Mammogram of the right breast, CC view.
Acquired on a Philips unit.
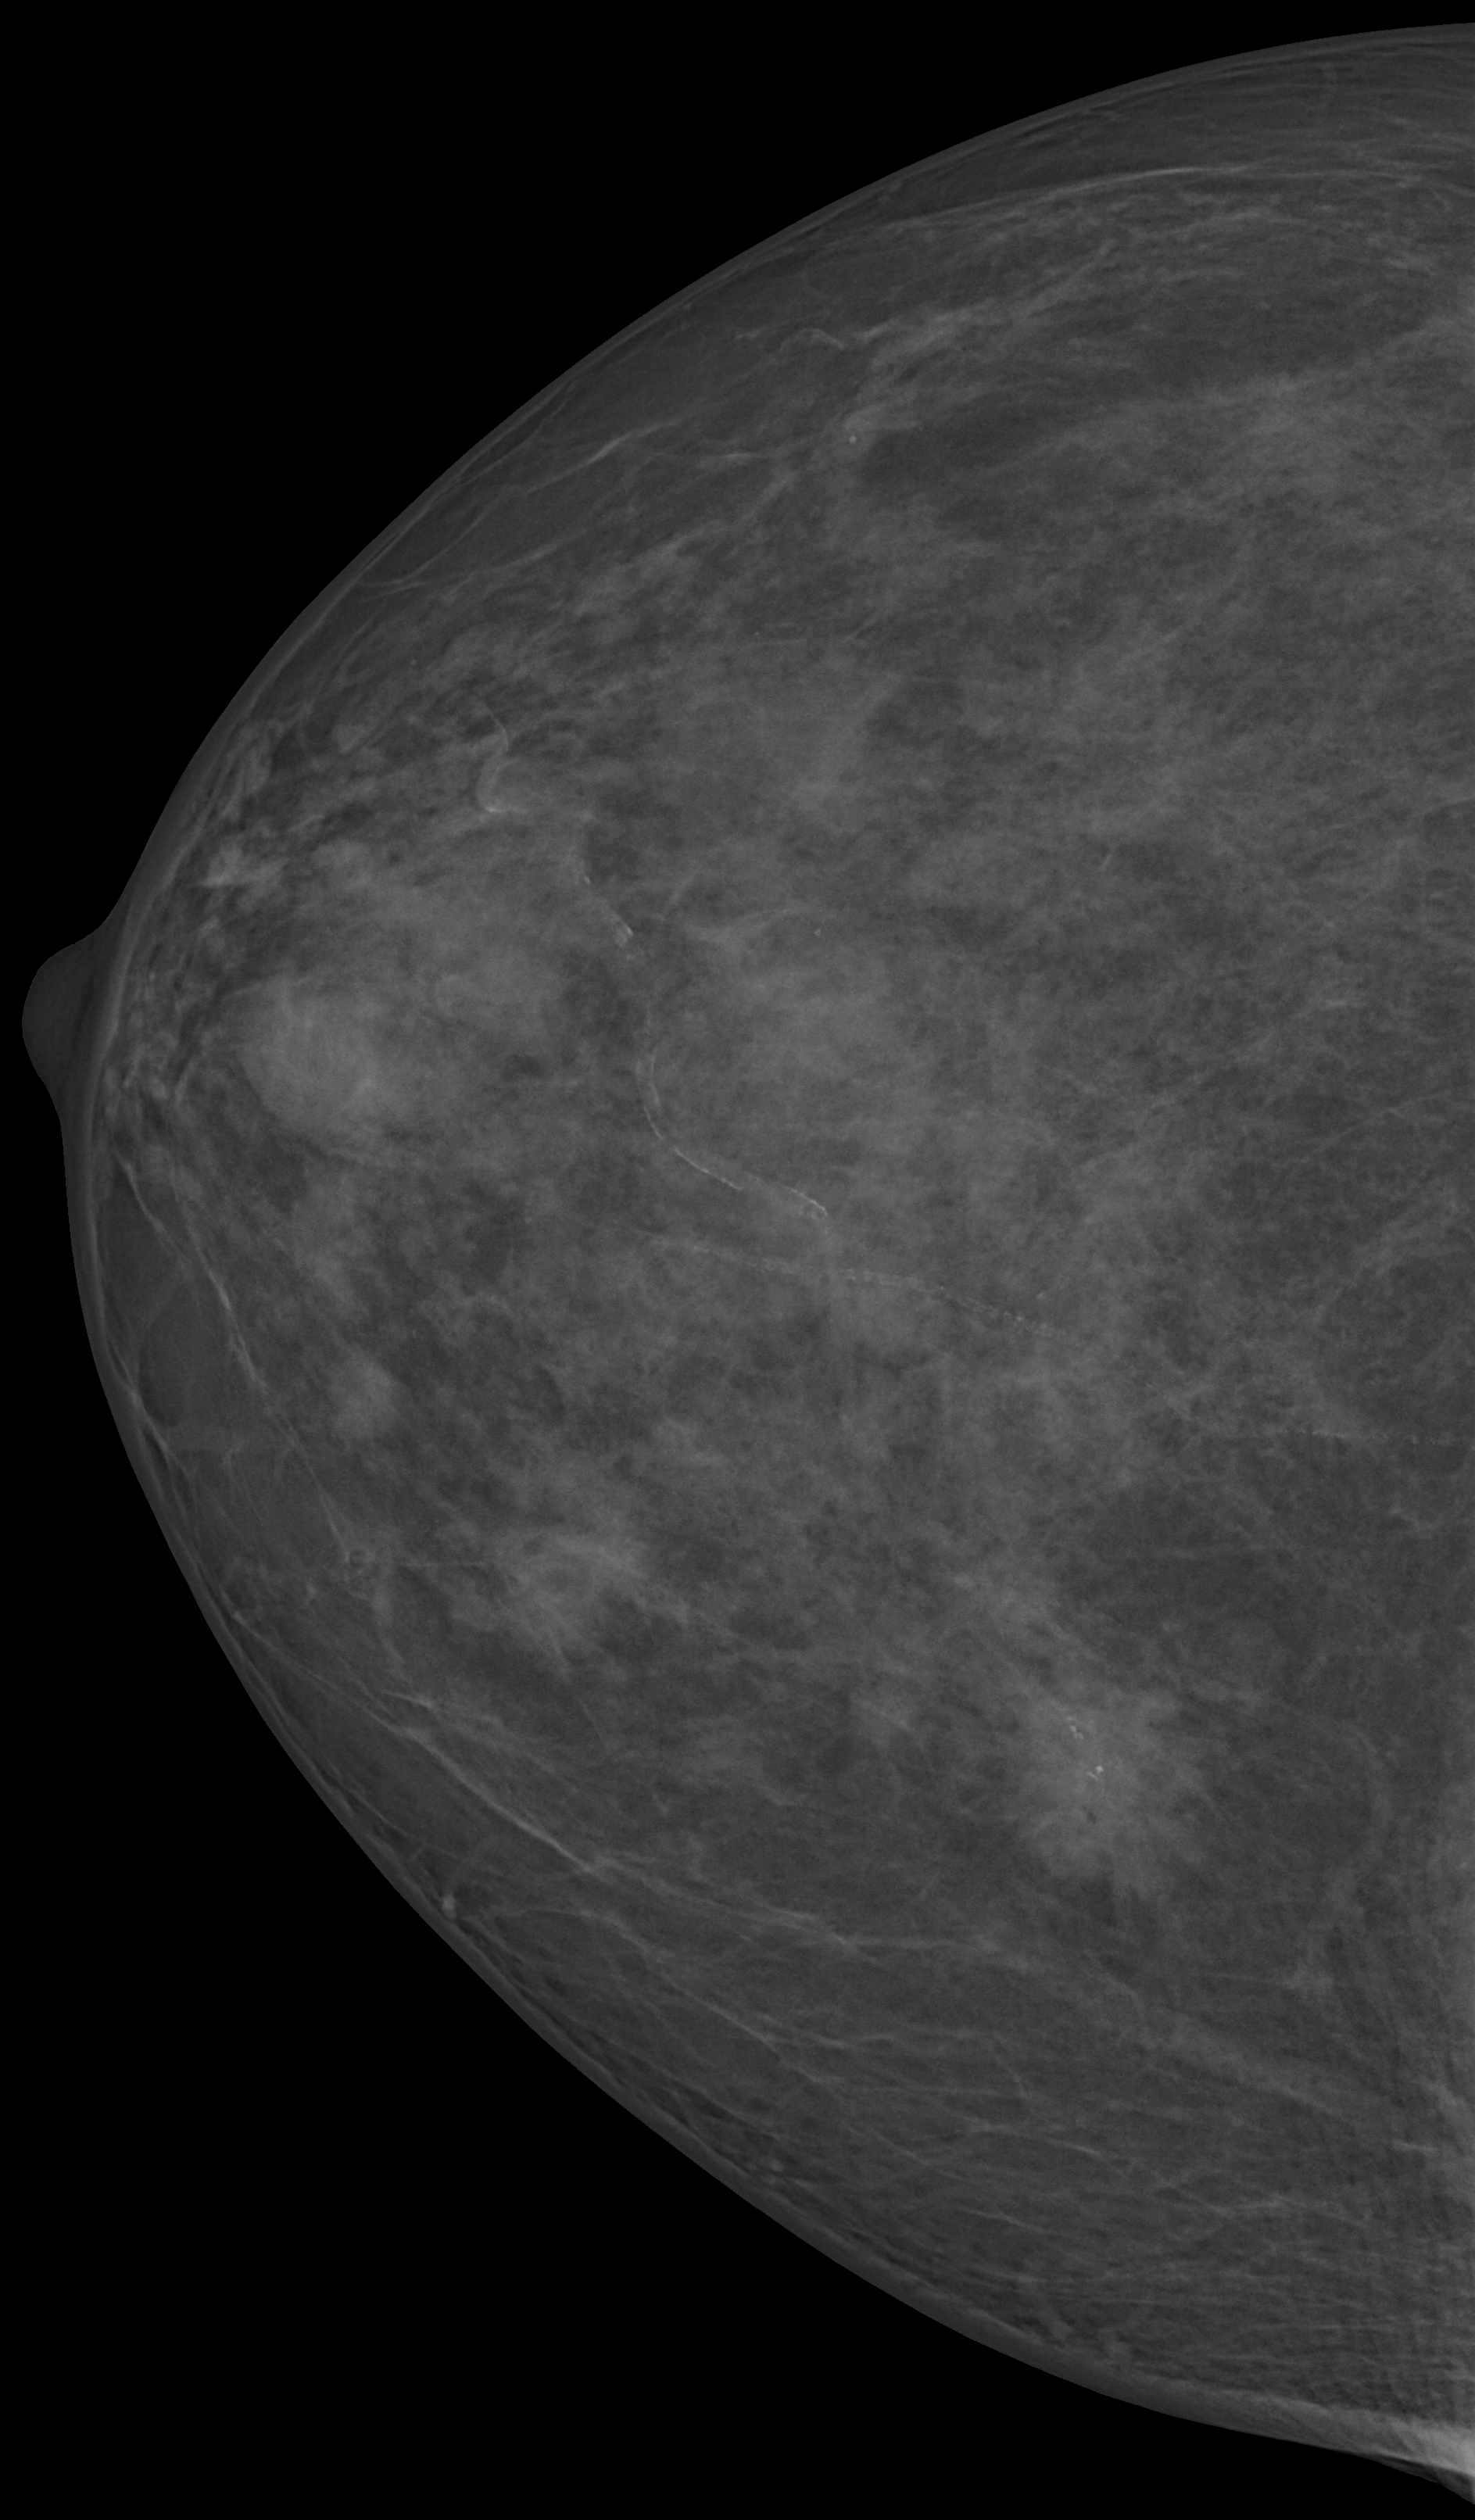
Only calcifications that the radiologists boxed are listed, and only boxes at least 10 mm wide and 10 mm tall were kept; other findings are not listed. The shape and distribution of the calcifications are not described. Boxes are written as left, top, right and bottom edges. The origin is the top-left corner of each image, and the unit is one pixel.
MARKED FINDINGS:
Marked in image 1: calcifications, at (left=1001, top=1670, right=1230, bottom=1910).
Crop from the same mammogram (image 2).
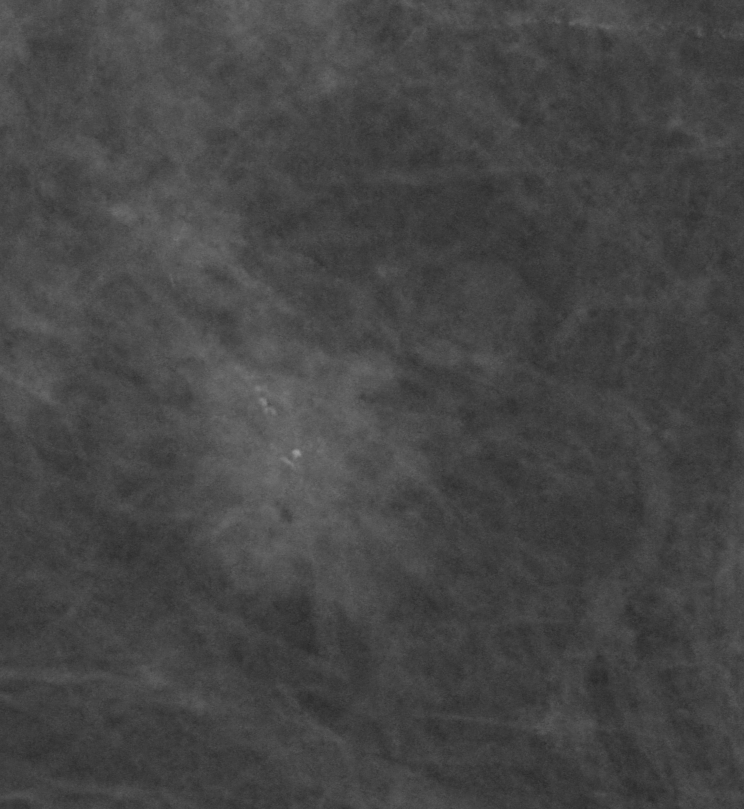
In image 2, one box marks calcifications, at (left=170, top=326, right=463, bottom=634).